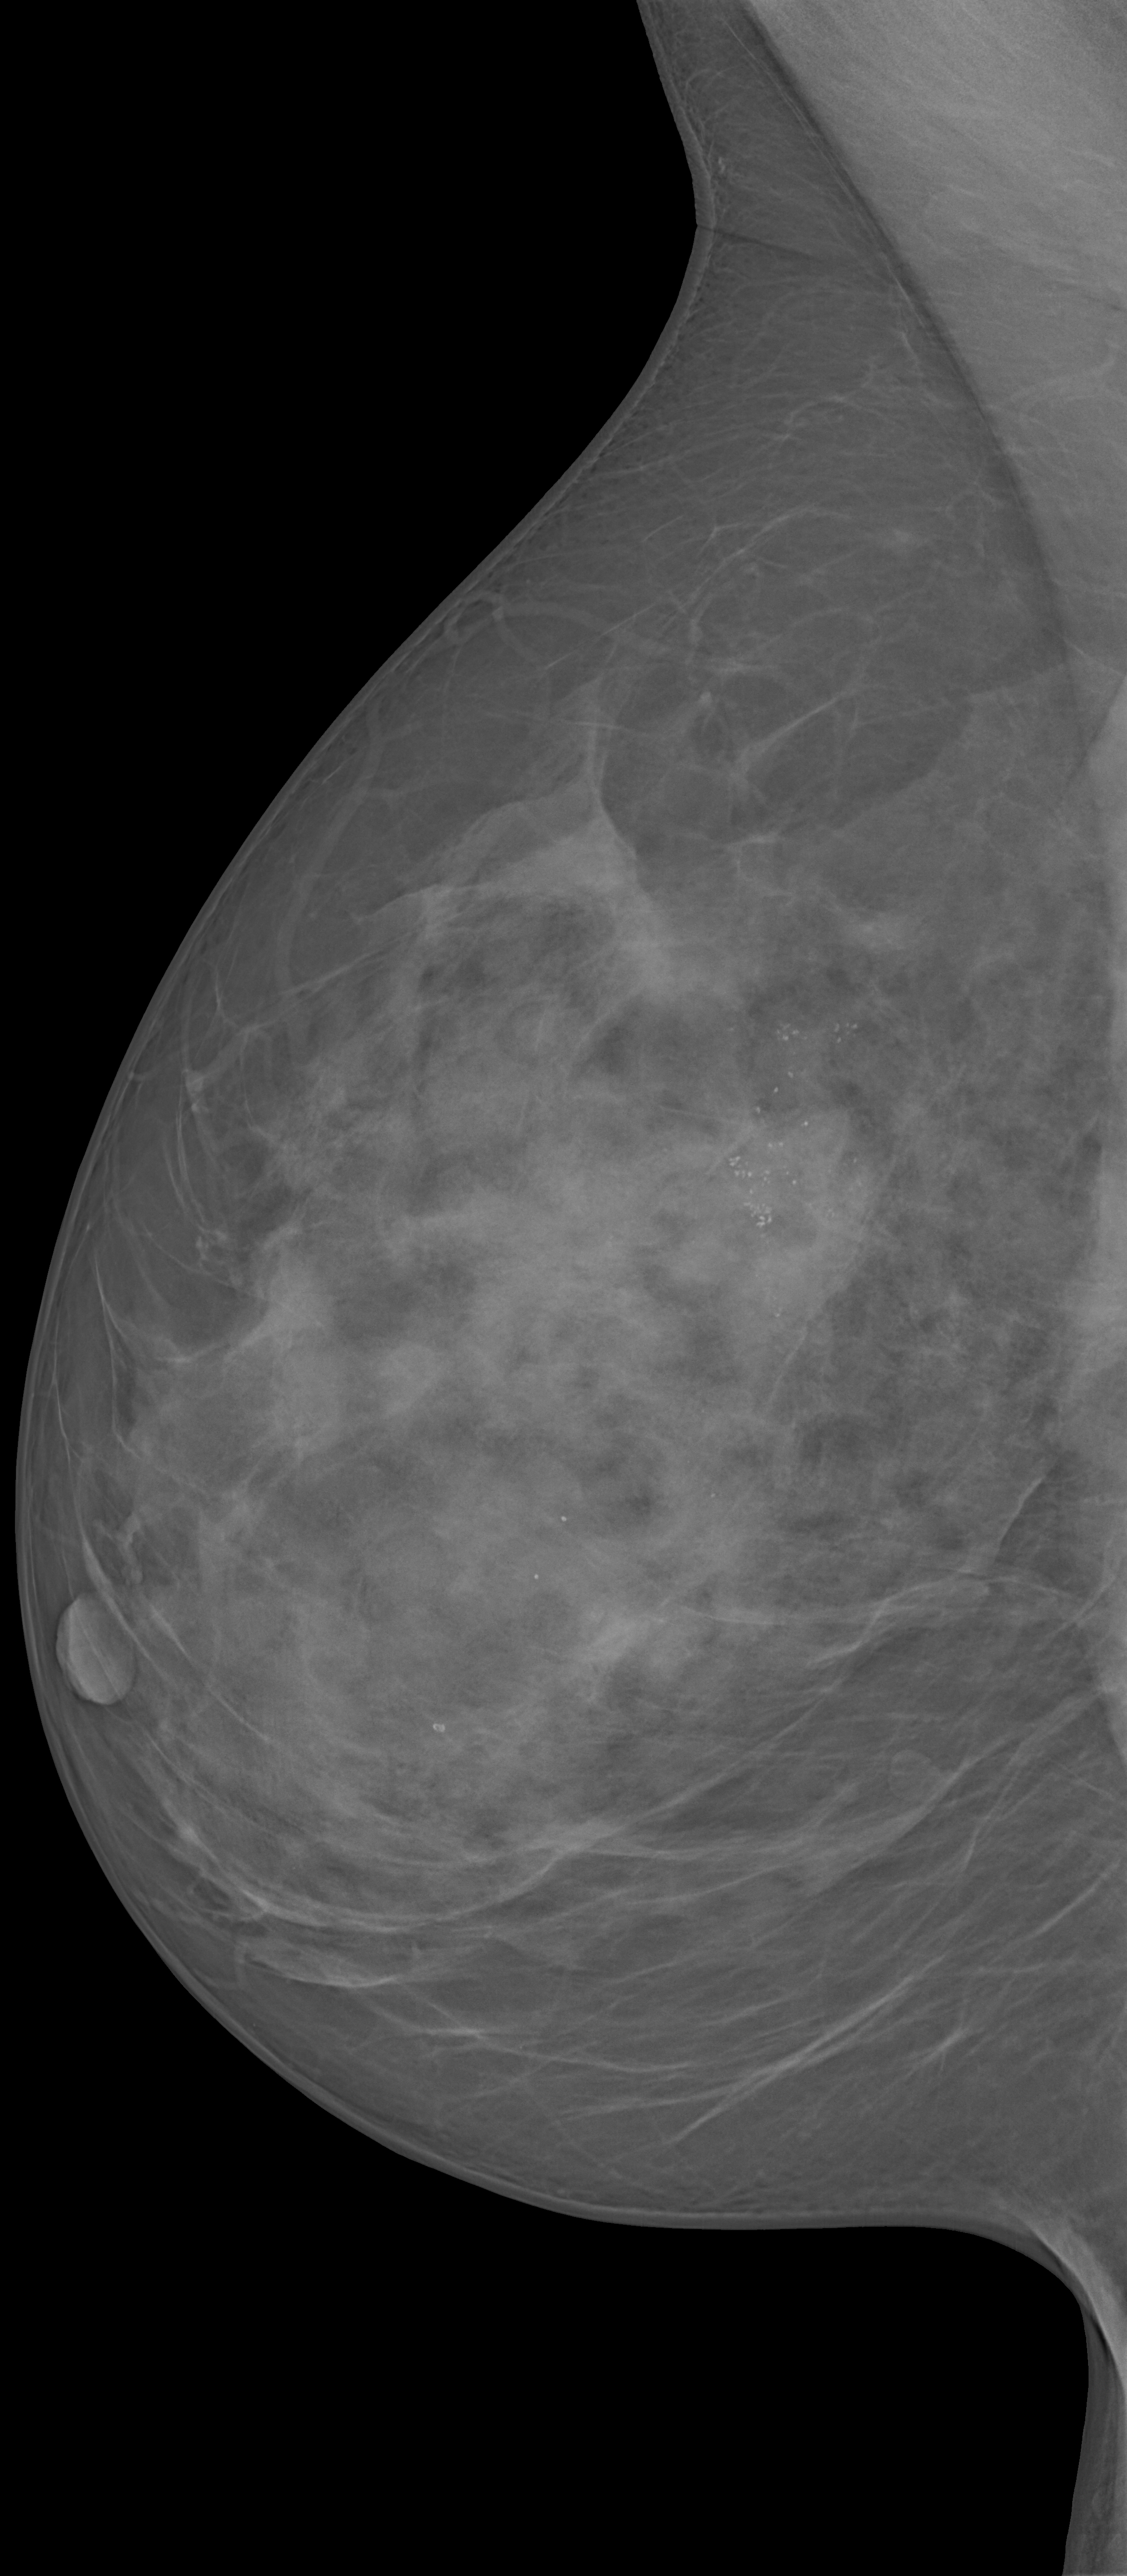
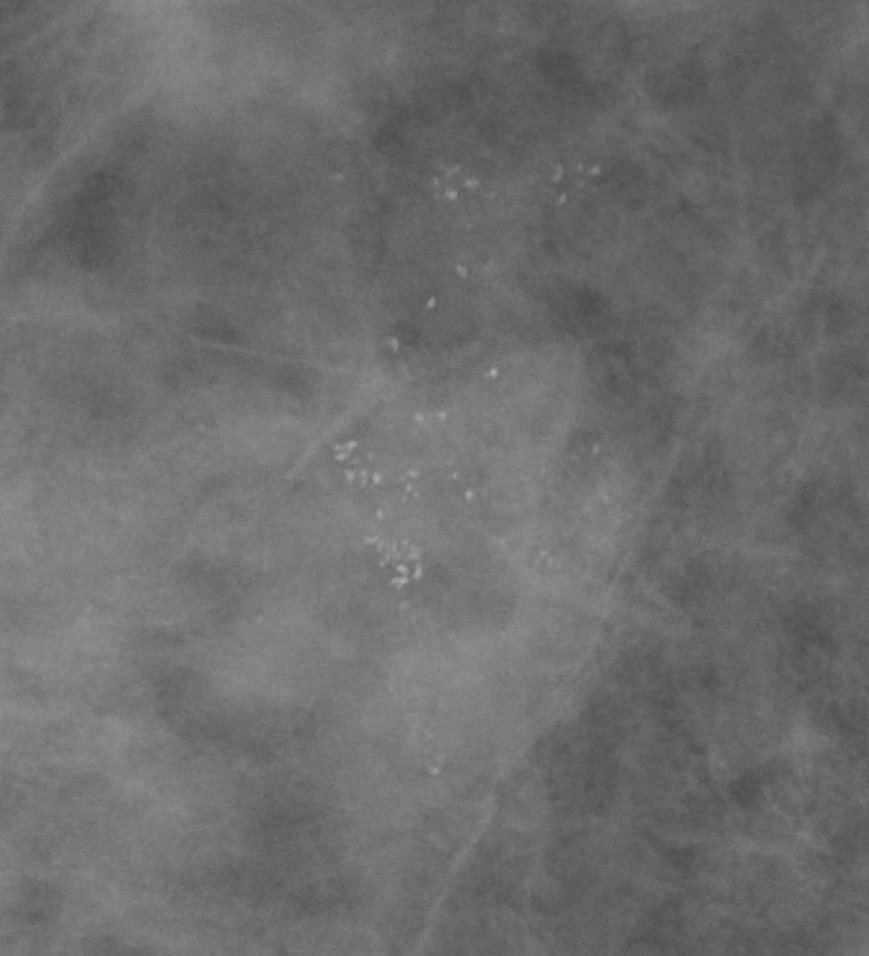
Mammogram of the right breast, MLO view.
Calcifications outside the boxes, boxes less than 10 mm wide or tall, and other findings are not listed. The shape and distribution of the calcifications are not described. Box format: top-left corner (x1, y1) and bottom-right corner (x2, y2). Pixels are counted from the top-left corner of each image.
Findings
Marked in image 1: microcalcifications, at {"x1": 734, "y1": 1013, "x2": 881, "y2": 1330}.
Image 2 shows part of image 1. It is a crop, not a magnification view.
In image 2, the box around the marked calcifications lies at {"x1": 345, "y1": 142, "x2": 650, "y2": 802}.